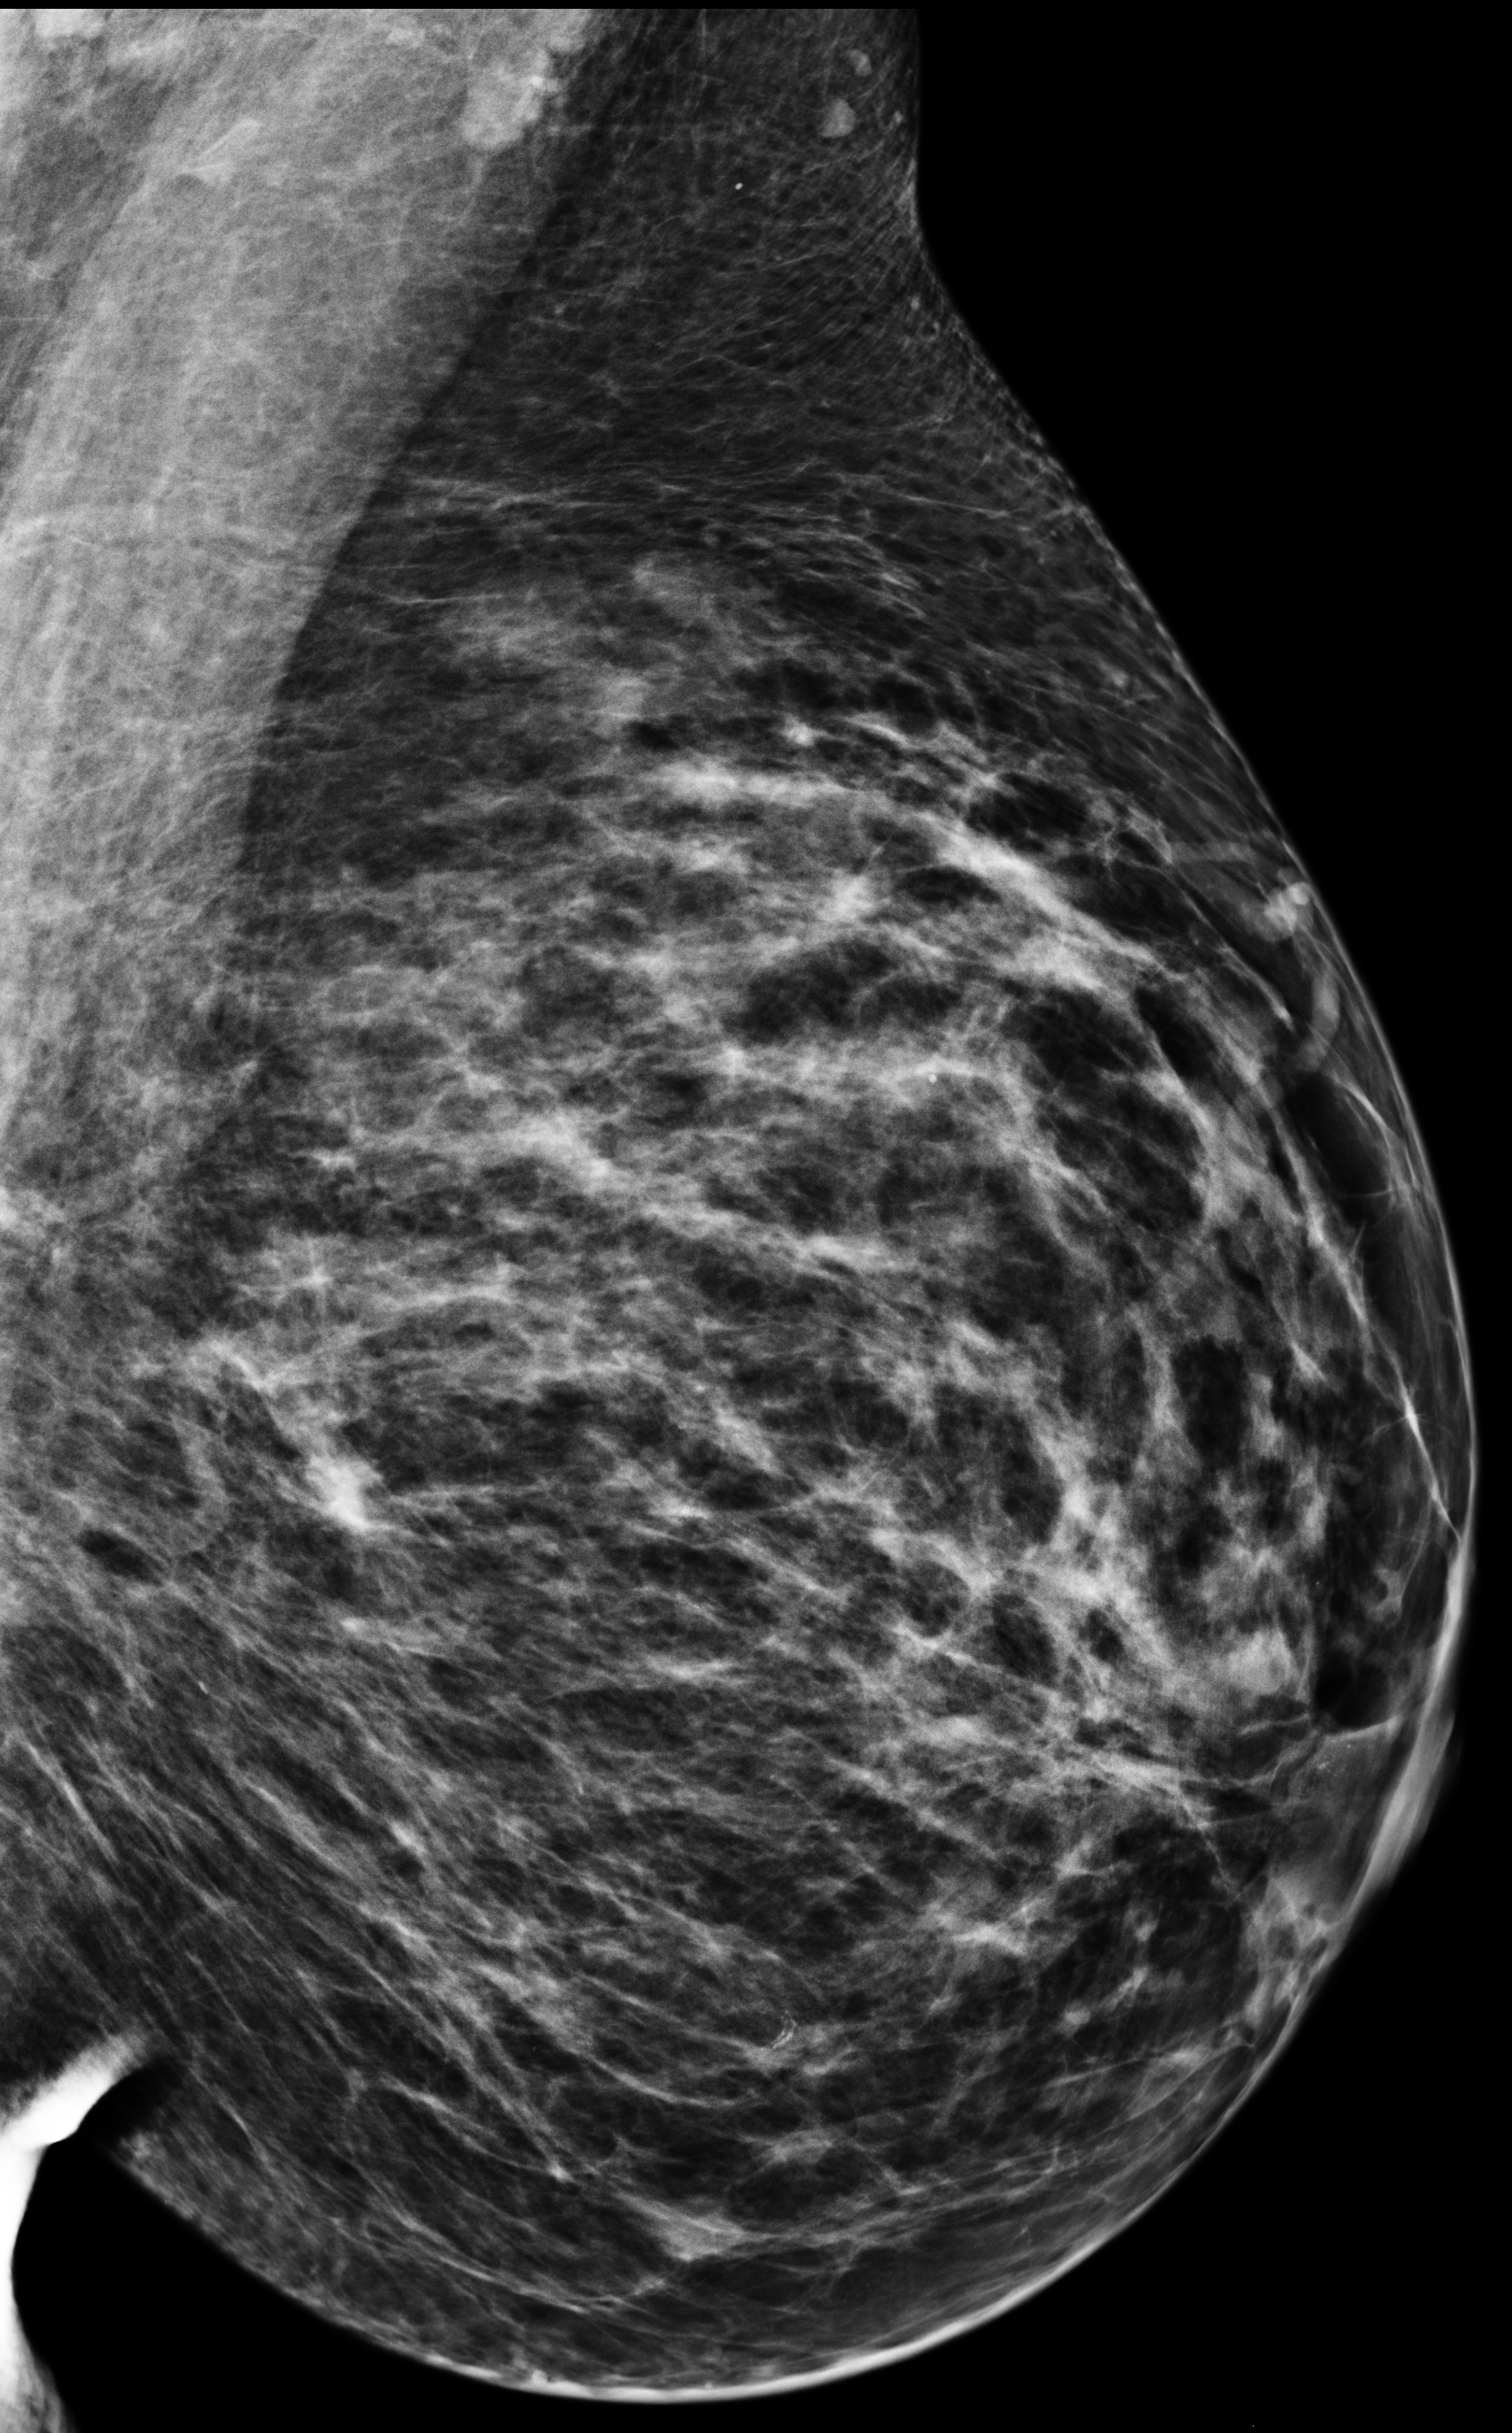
Digital mammography, left breast, MLO projection.
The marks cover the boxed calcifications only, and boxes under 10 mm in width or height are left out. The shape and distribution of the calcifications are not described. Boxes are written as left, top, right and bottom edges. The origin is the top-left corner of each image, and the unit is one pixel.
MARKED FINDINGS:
Microcalcifications are marked in image 1 (two boxes): {"left": 265, "top": 1444, "right": 442, "bottom": 1639} and {"left": 710, "top": 1936, "right": 885, "bottom": 2125}.
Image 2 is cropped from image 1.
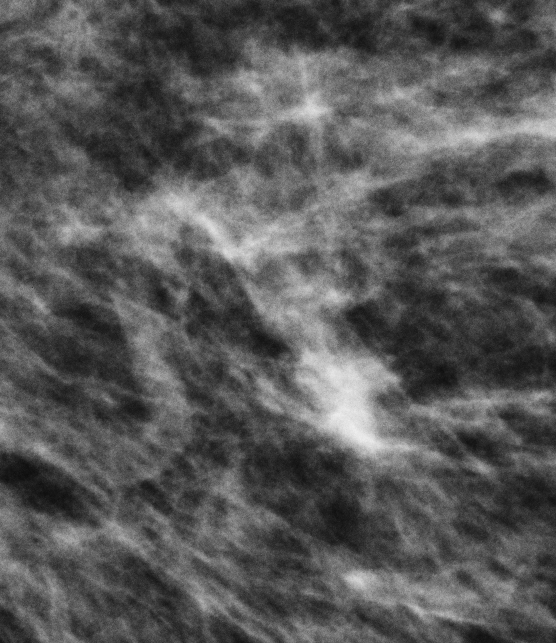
The marked calcifications lie within {"left": 241, "top": 334, "right": 481, "bottom": 600} in image 2.
Image 2 contains the first of the boxes listed for image 1.
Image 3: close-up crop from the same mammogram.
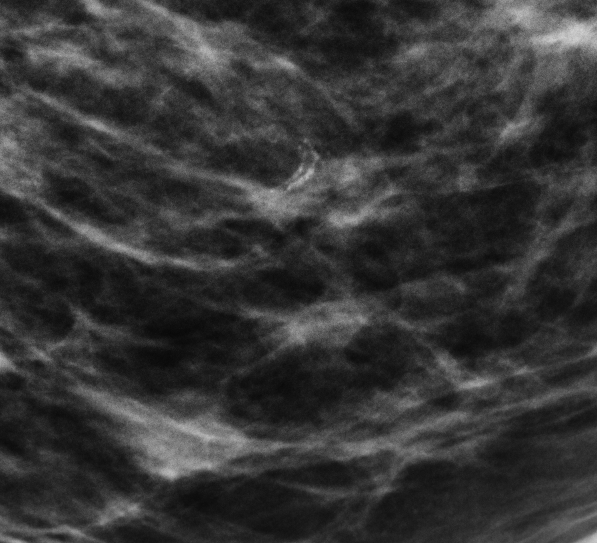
In image 3, the box around the marked calcifications lies at {"left": 202, "top": 37, "right": 439, "bottom": 294}.
Image 3 contains the second of the boxes listed for image 1.